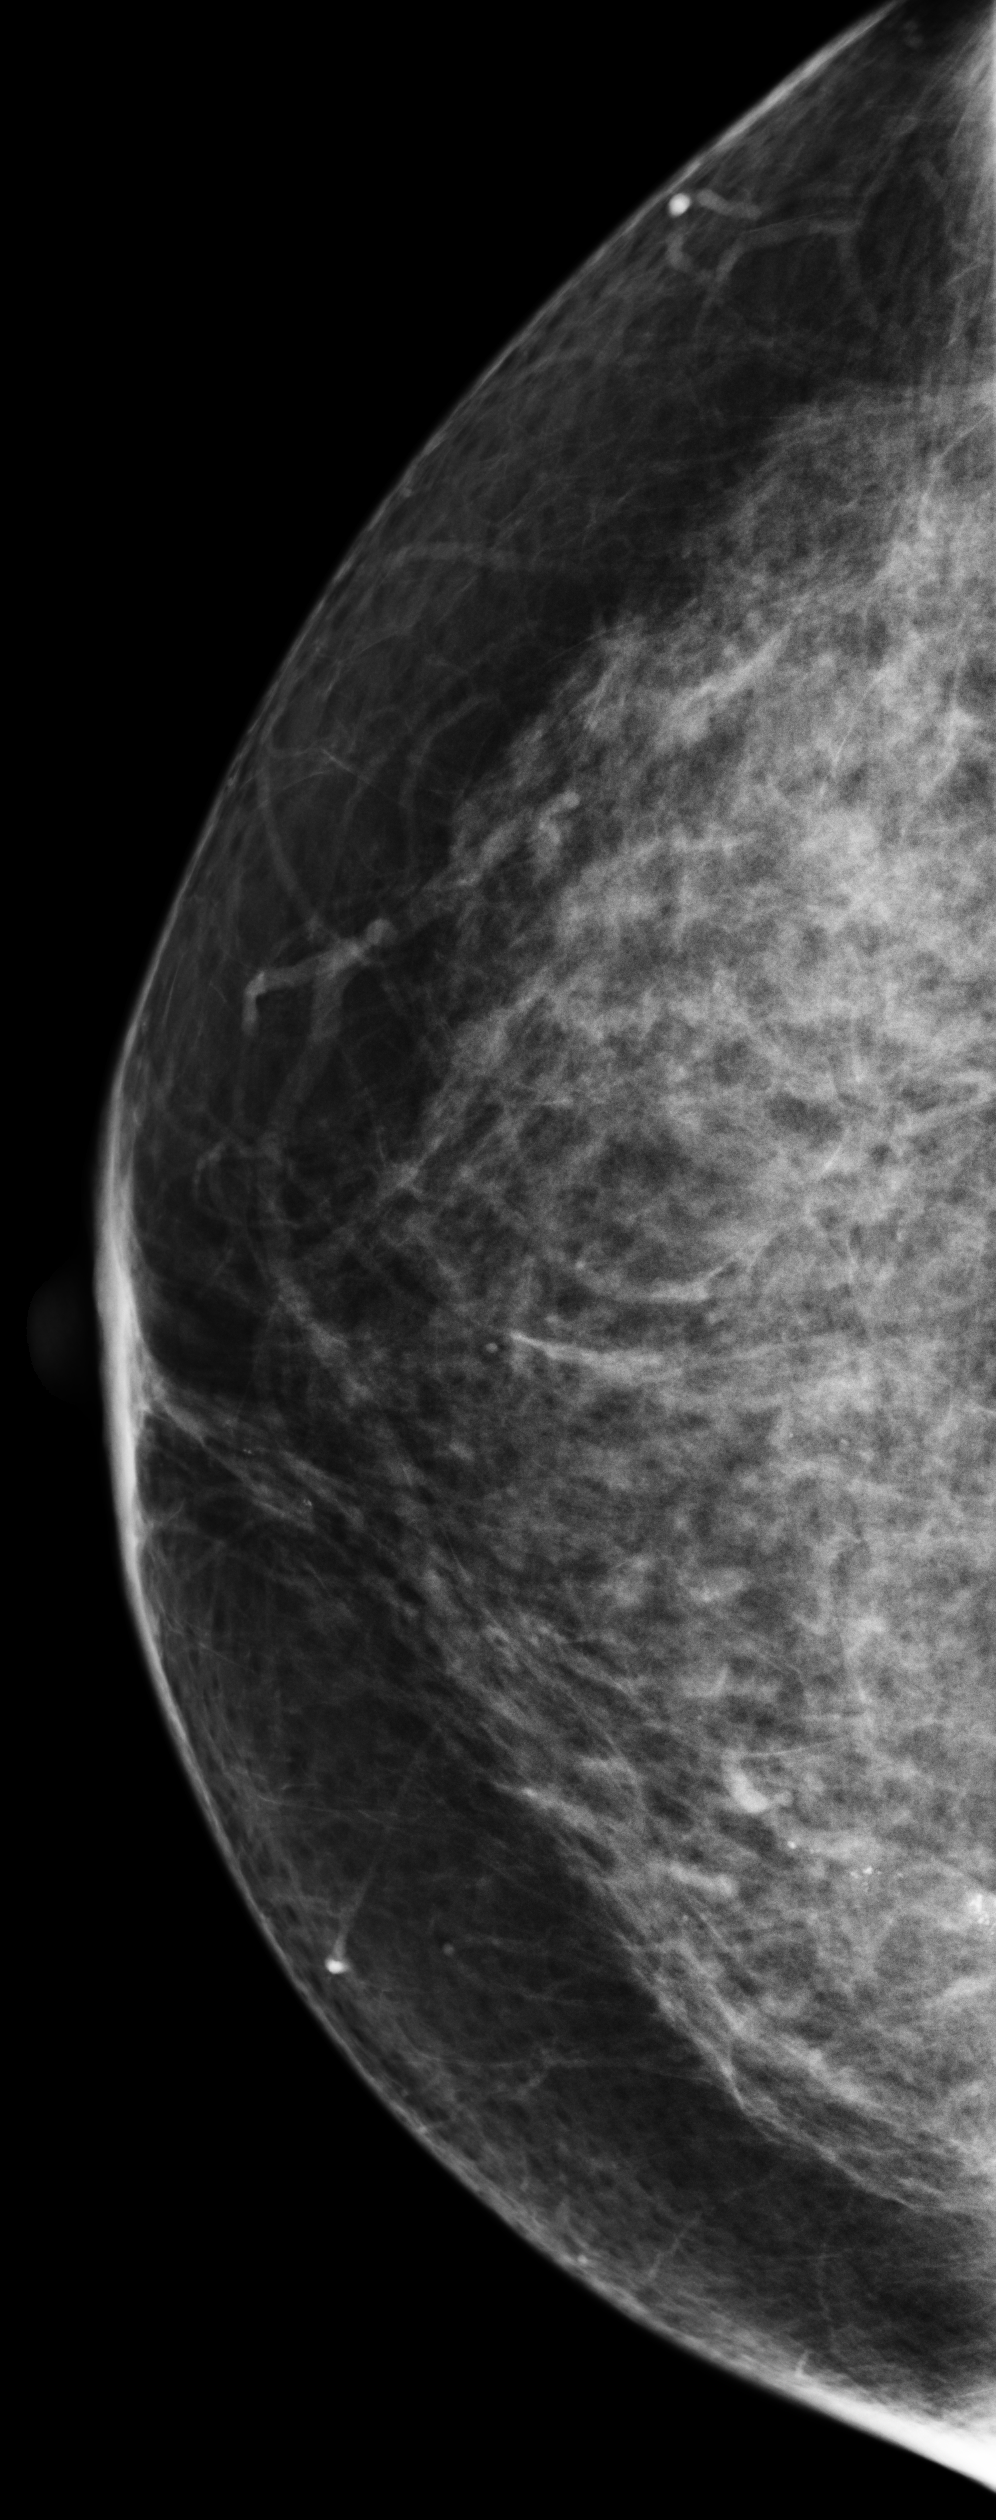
Right craniocaudal mammogram.
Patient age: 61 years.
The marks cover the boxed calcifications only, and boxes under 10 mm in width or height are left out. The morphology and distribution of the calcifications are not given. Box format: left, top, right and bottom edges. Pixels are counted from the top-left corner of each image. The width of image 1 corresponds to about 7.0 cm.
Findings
Marked in image 1: calcifications, at {"left": 136, "top": 1361, "right": 340, "bottom": 1544}.
The box measures about 14 x 13 mm (width x height).
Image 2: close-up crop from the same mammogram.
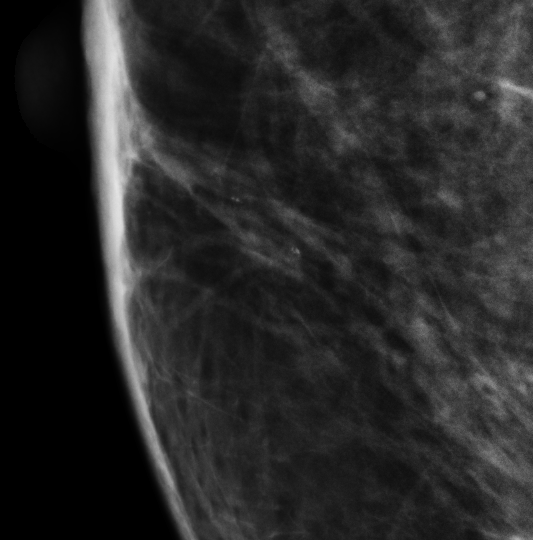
Calcifications are marked in image 2 (one box): {"left": 124, "top": 109, "right": 328, "bottom": 292}.